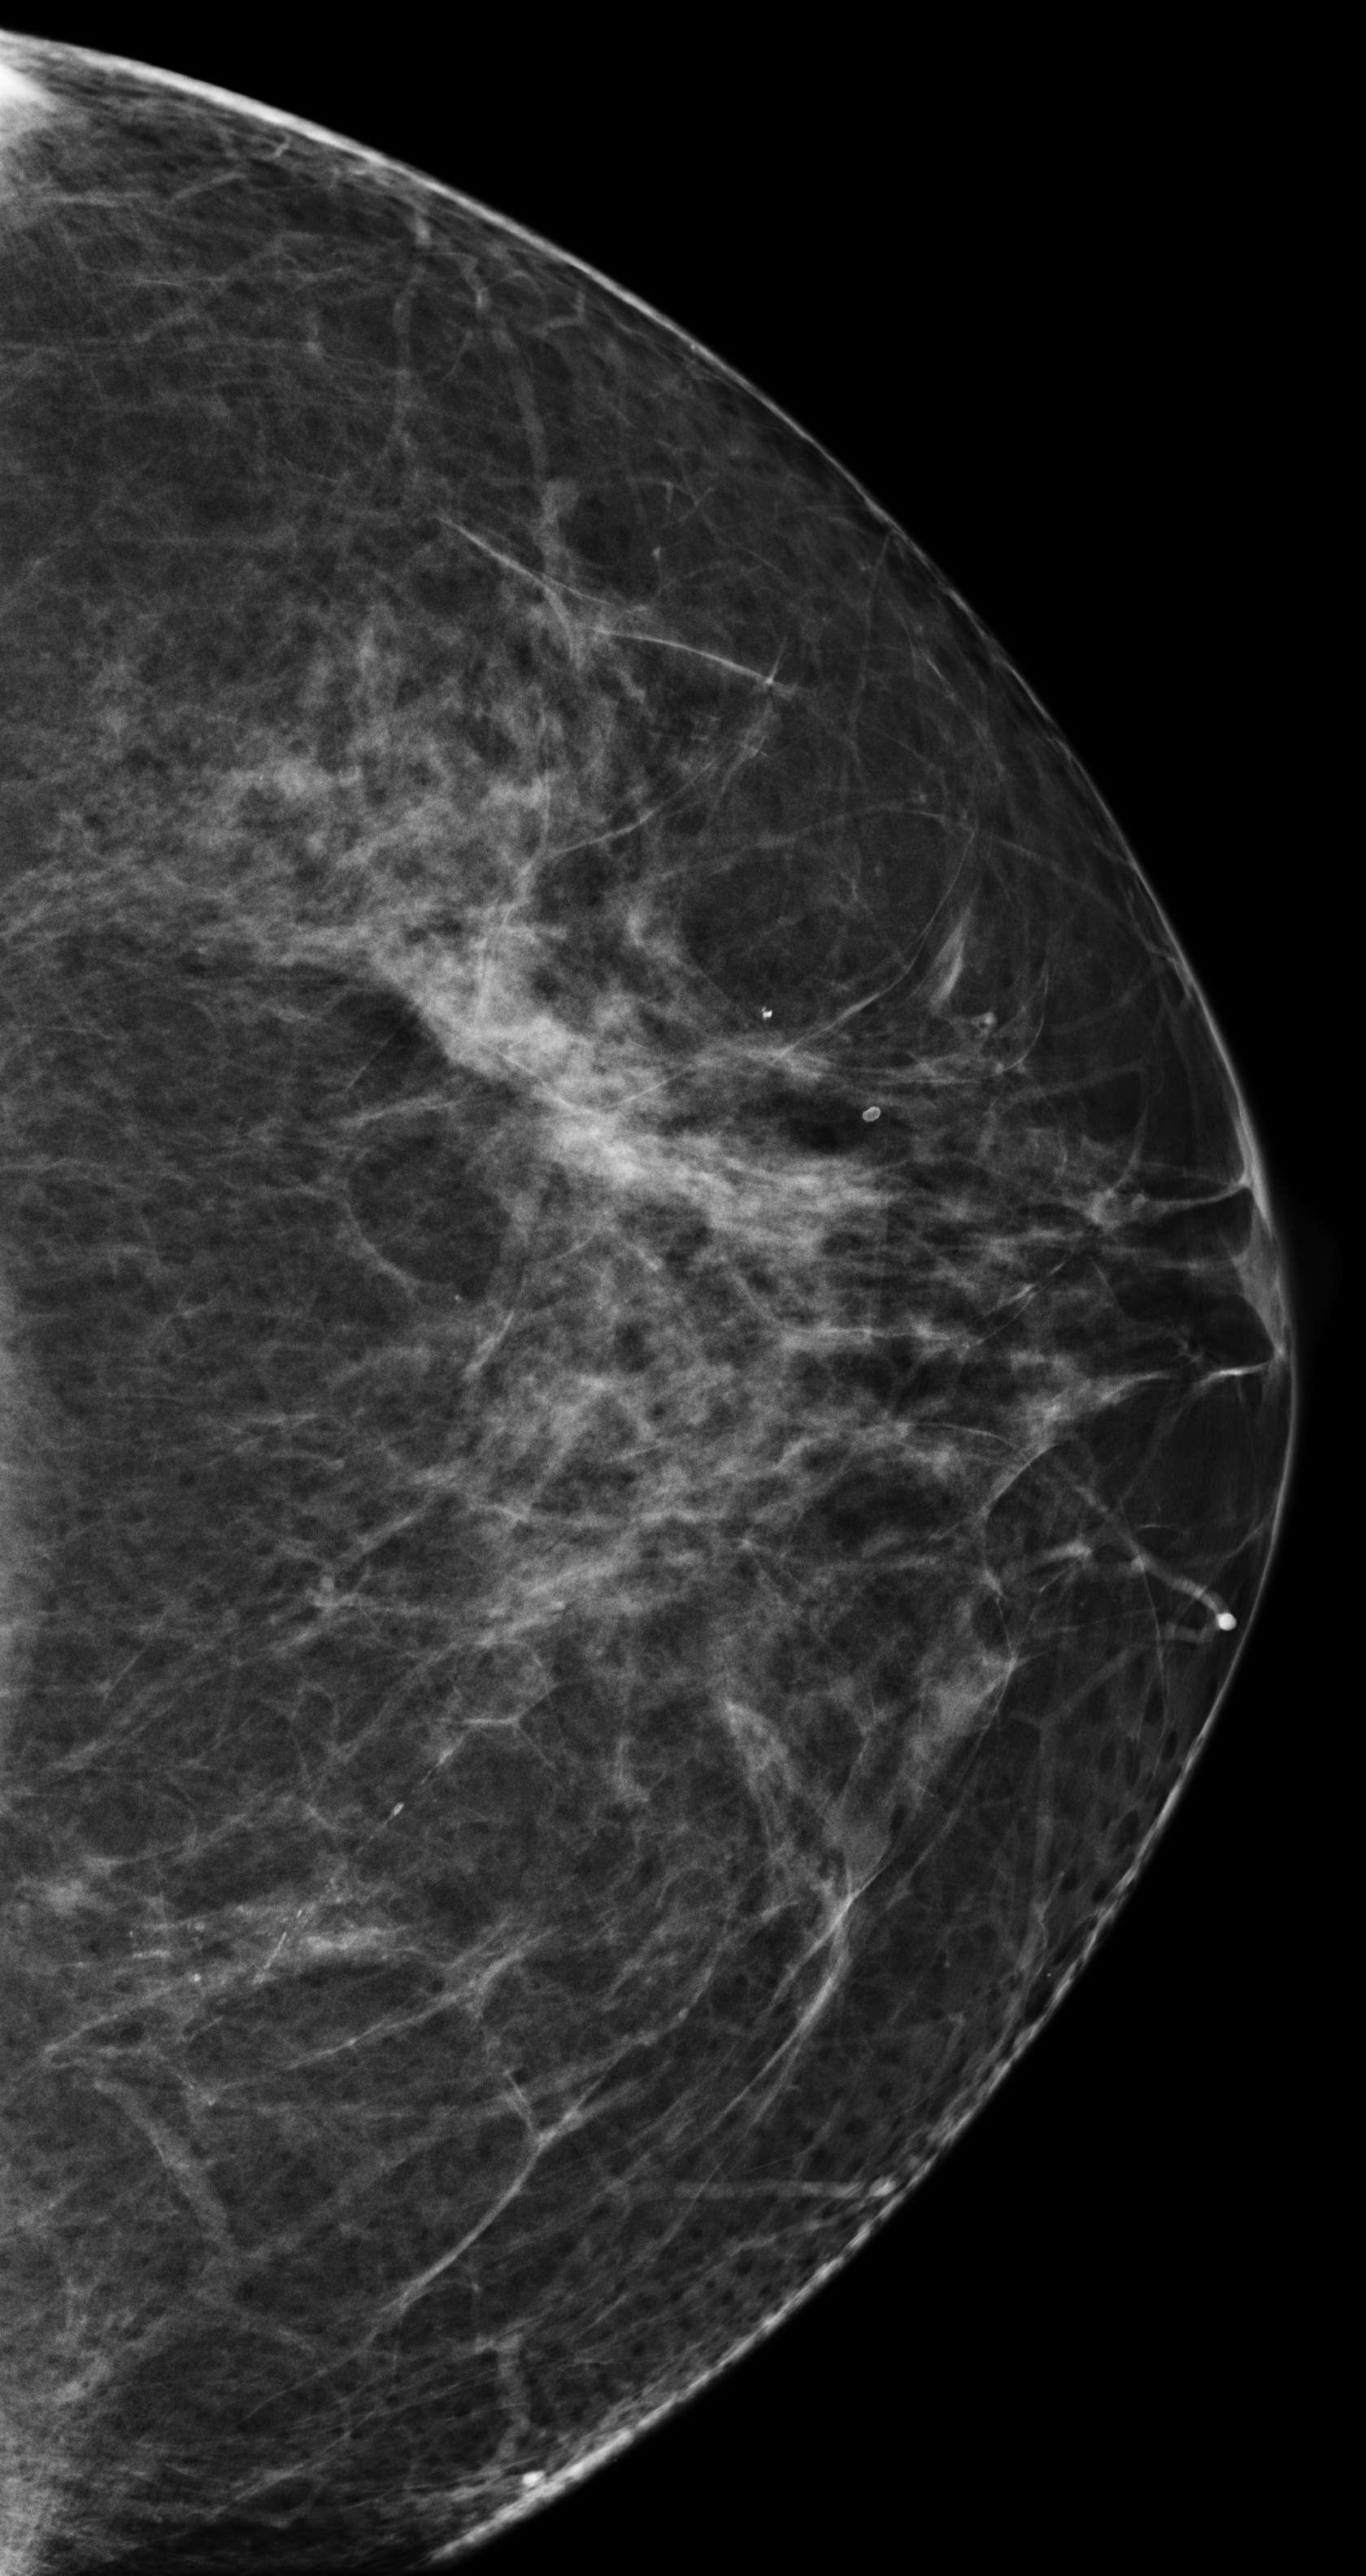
Mammogram of the left breast, craniocaudal (CC) view.
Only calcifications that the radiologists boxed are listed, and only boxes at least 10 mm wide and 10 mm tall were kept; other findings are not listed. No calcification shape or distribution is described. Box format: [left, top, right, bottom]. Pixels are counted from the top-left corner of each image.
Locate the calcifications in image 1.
In image 1, one box marks microcalcifications, at [147, 1838, 400, 2021].
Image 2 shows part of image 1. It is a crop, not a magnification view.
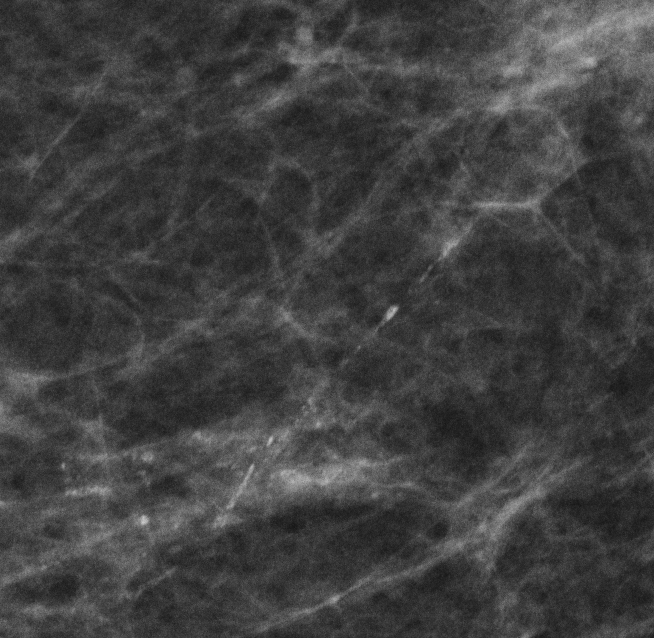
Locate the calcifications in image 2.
In image 2, one box marks microcalcifications, at [83, 348, 394, 573].